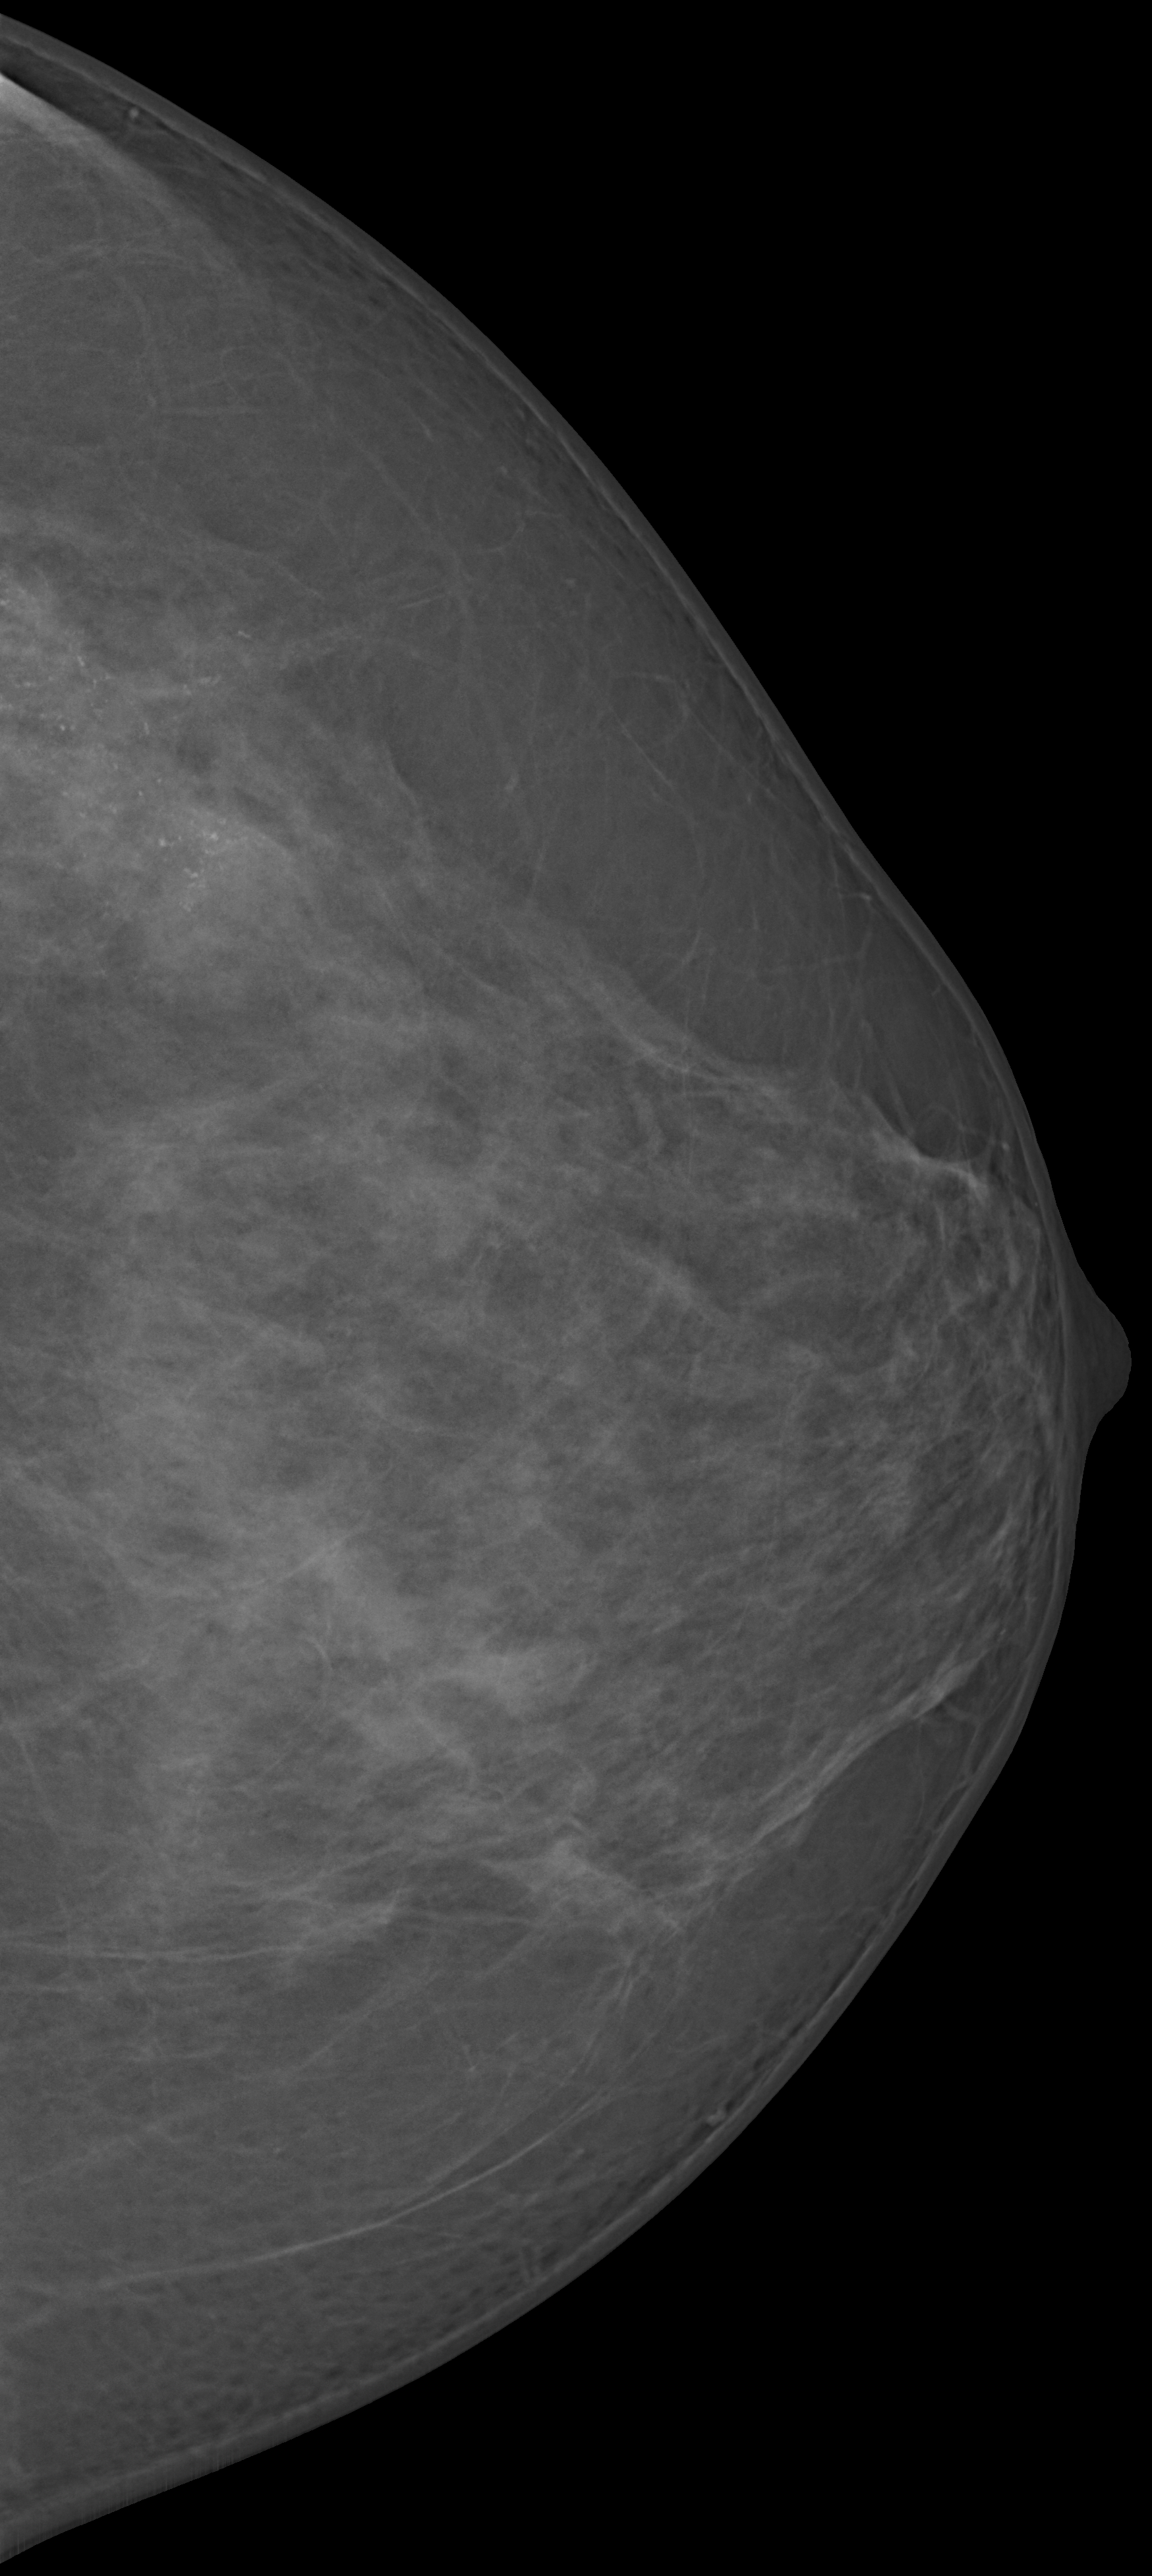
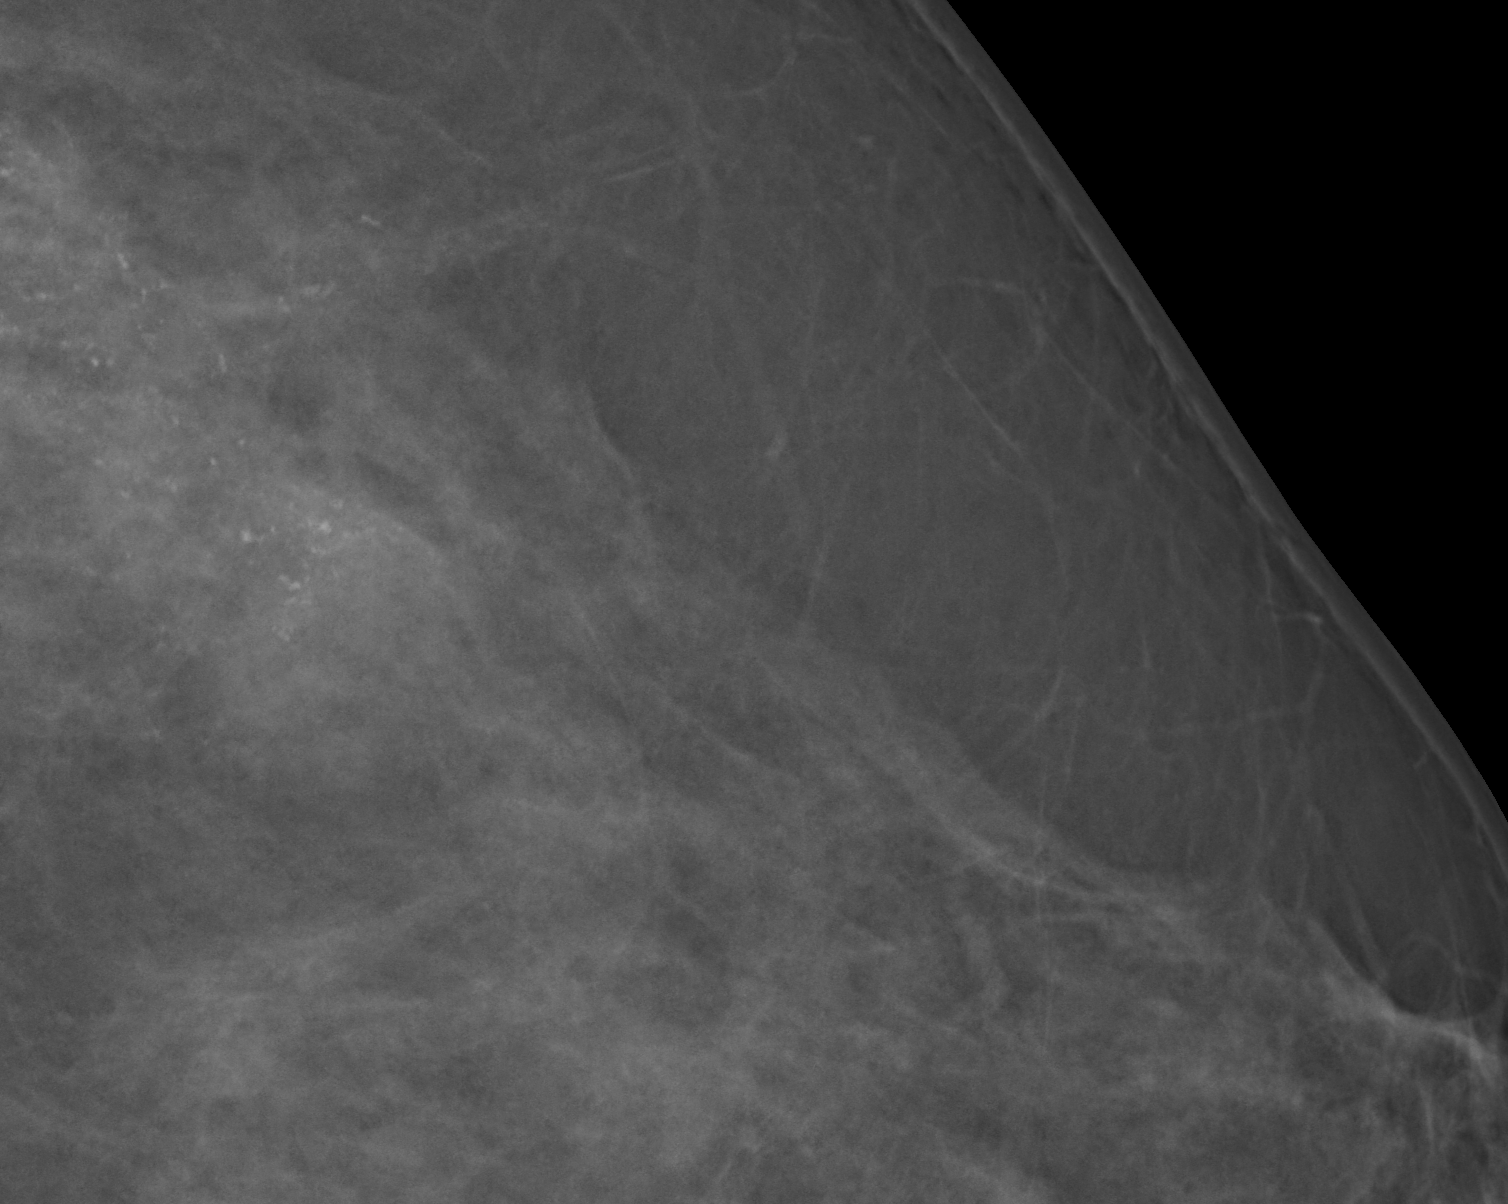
This is the craniocaudal (CC) view of the left breast.
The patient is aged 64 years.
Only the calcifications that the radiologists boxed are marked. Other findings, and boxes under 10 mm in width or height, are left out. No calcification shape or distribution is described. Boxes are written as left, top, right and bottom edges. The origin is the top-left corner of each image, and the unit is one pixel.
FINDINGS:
The radiologists marked calcifications in image 1: {"left": 14, "top": 531, "right": 236, "bottom": 964}.
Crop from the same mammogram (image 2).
In image 2, the box around the marked calcifications lies at {"left": 22, "top": 63, "right": 358, "bottom": 721}.